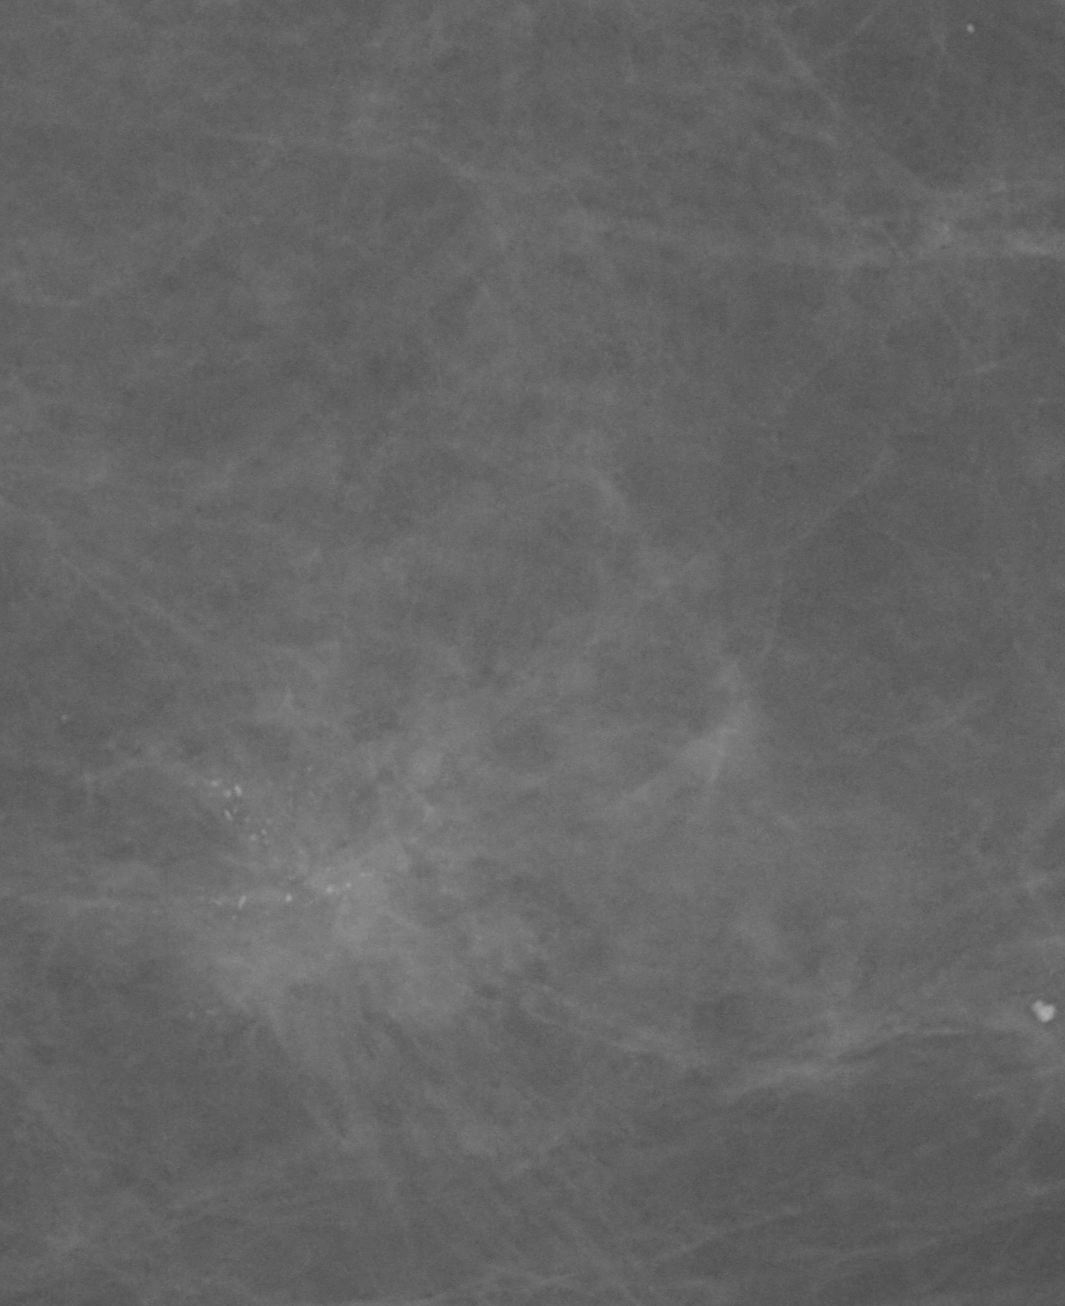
Part of a mammogram, cropped from the full view.
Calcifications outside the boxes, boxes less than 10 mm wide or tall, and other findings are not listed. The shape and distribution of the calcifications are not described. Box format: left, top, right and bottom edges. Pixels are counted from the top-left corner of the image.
In the image, one box marks microcalcifications, at (left=165, top=761, right=480, bottom=1063).